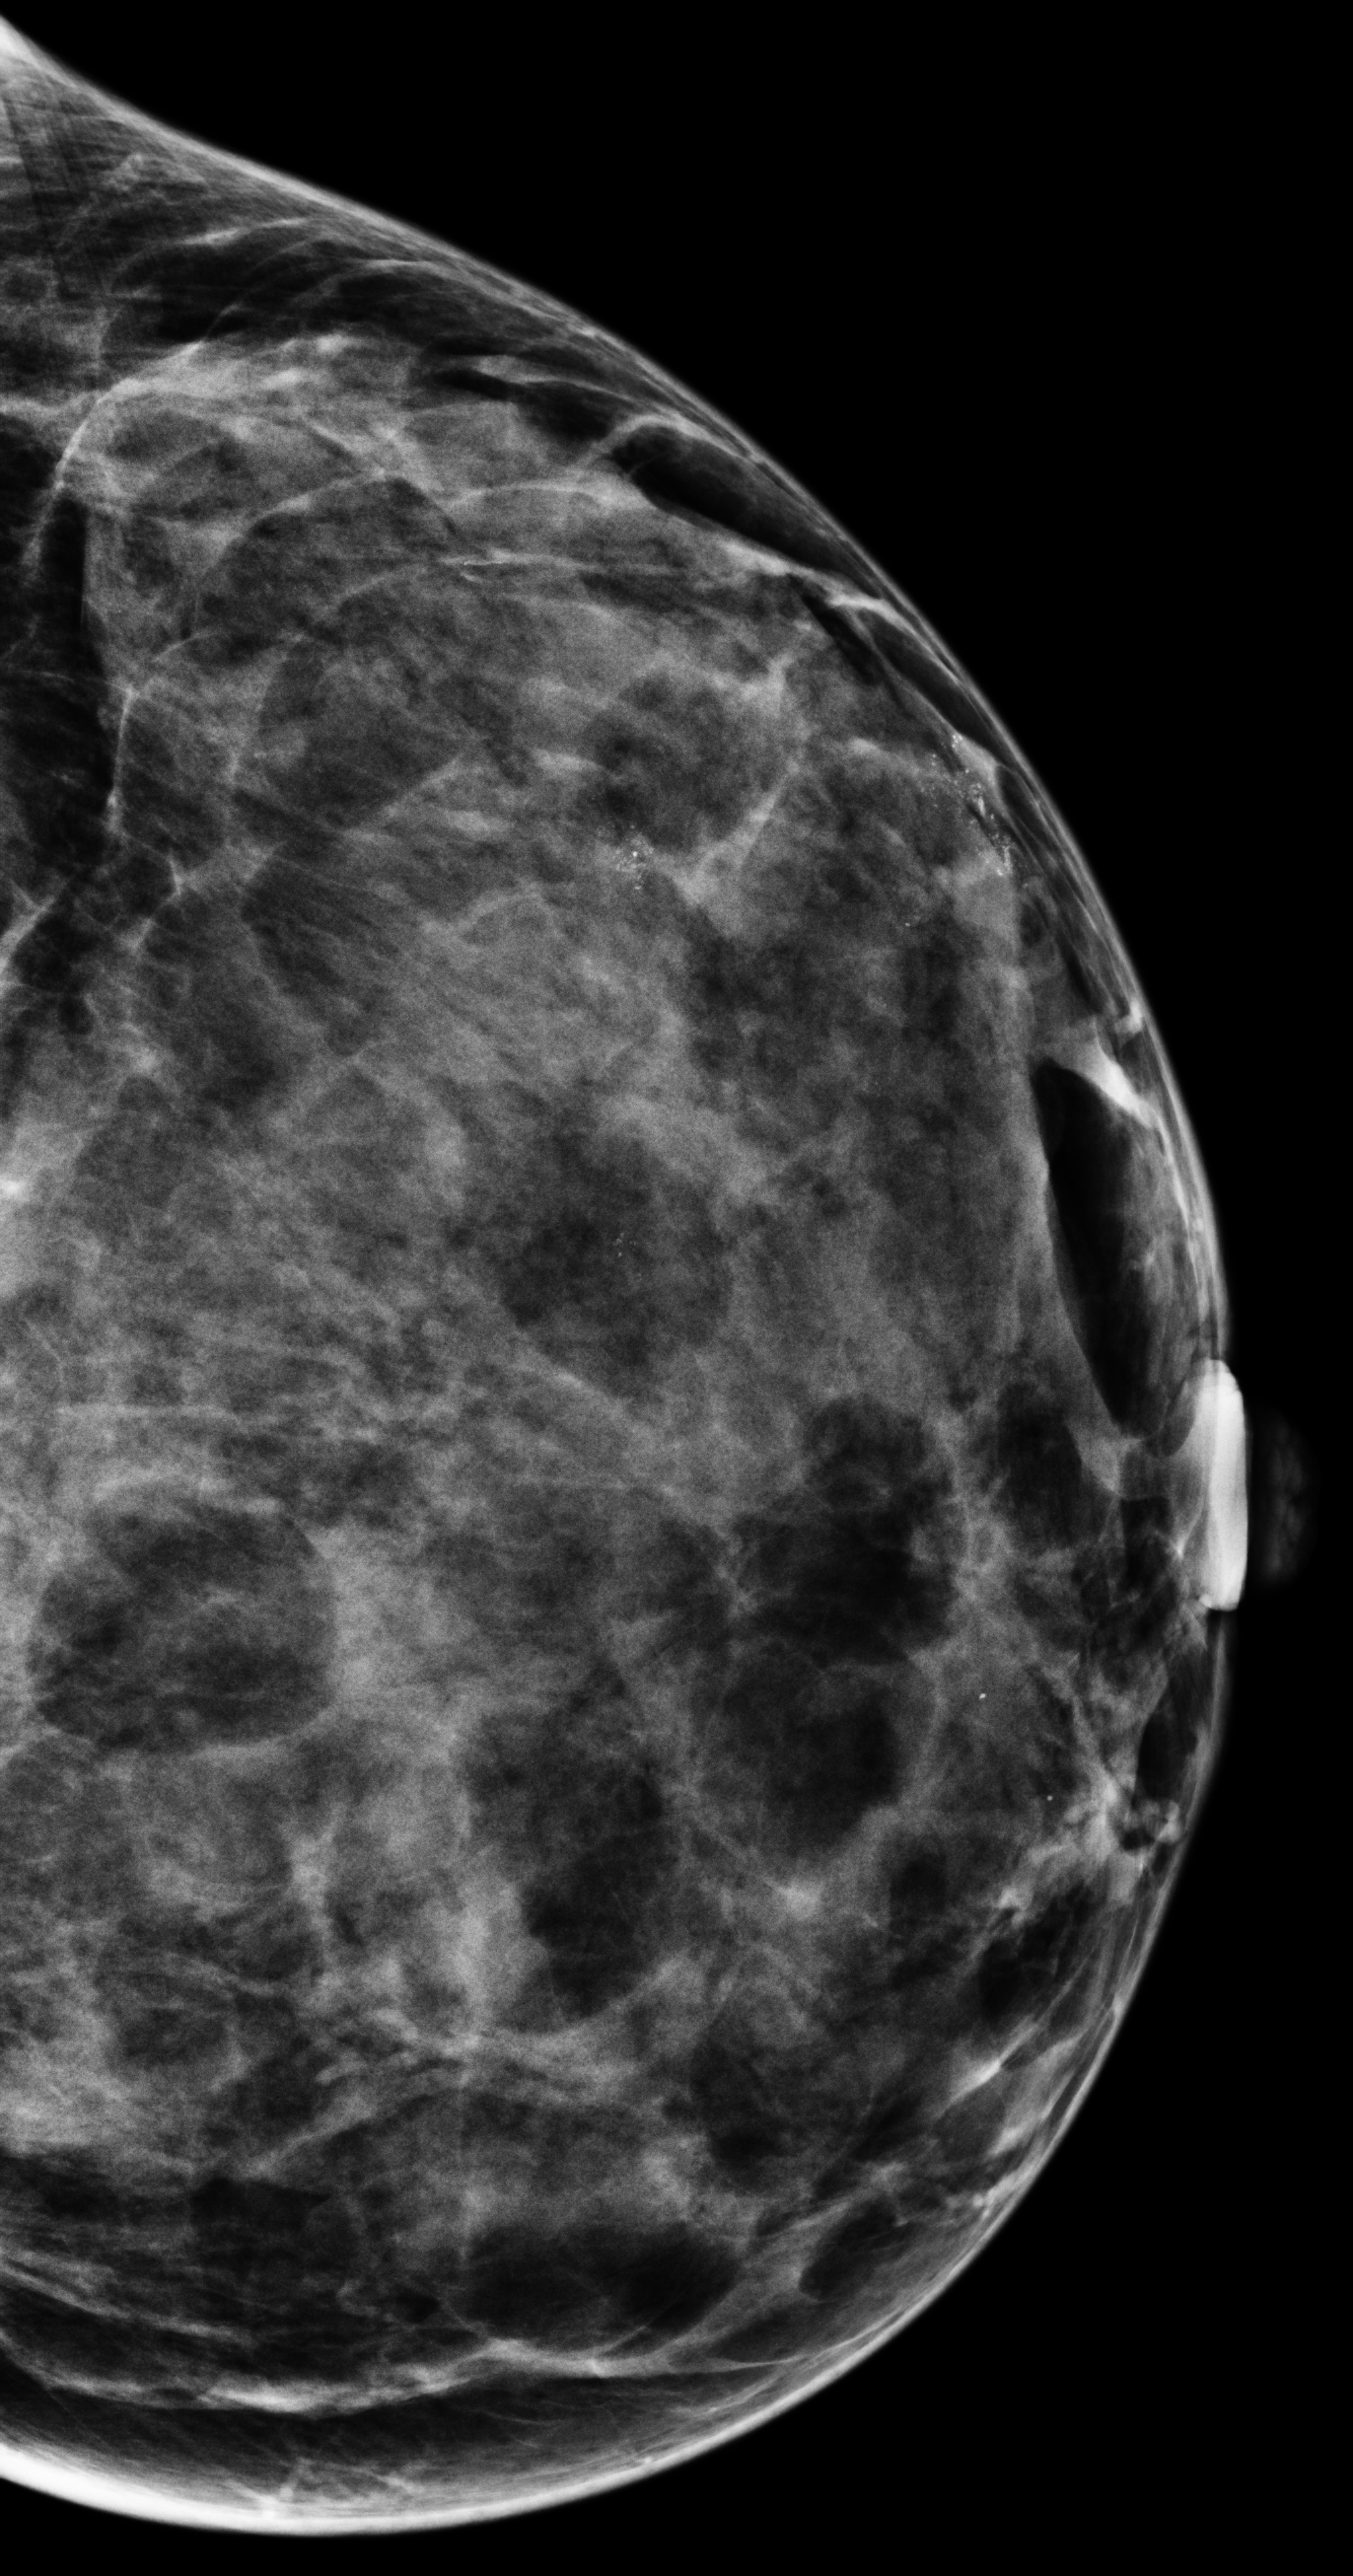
Digital mammography, left breast, craniocaudal (CC) projection.
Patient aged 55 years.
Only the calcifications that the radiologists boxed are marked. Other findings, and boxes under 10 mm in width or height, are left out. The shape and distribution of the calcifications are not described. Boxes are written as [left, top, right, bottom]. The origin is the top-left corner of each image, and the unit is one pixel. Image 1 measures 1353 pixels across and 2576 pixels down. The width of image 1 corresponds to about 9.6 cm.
{"image": 1, "finding": "microcalcifications", "boxes": [[852, 685, 1055, 957]], "box_sizes": ["14 x 19 mm"]}
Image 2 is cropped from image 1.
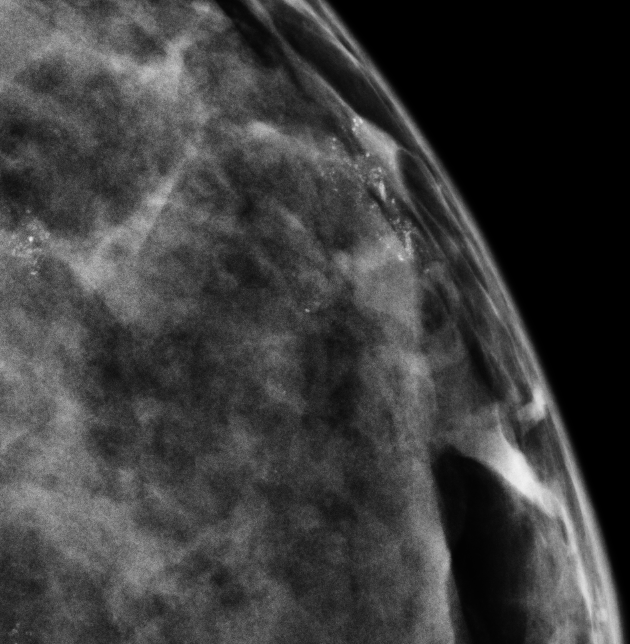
{"image": 2, "finding": "microcalcifications", "boxes": [[251, 68, 457, 343]]}